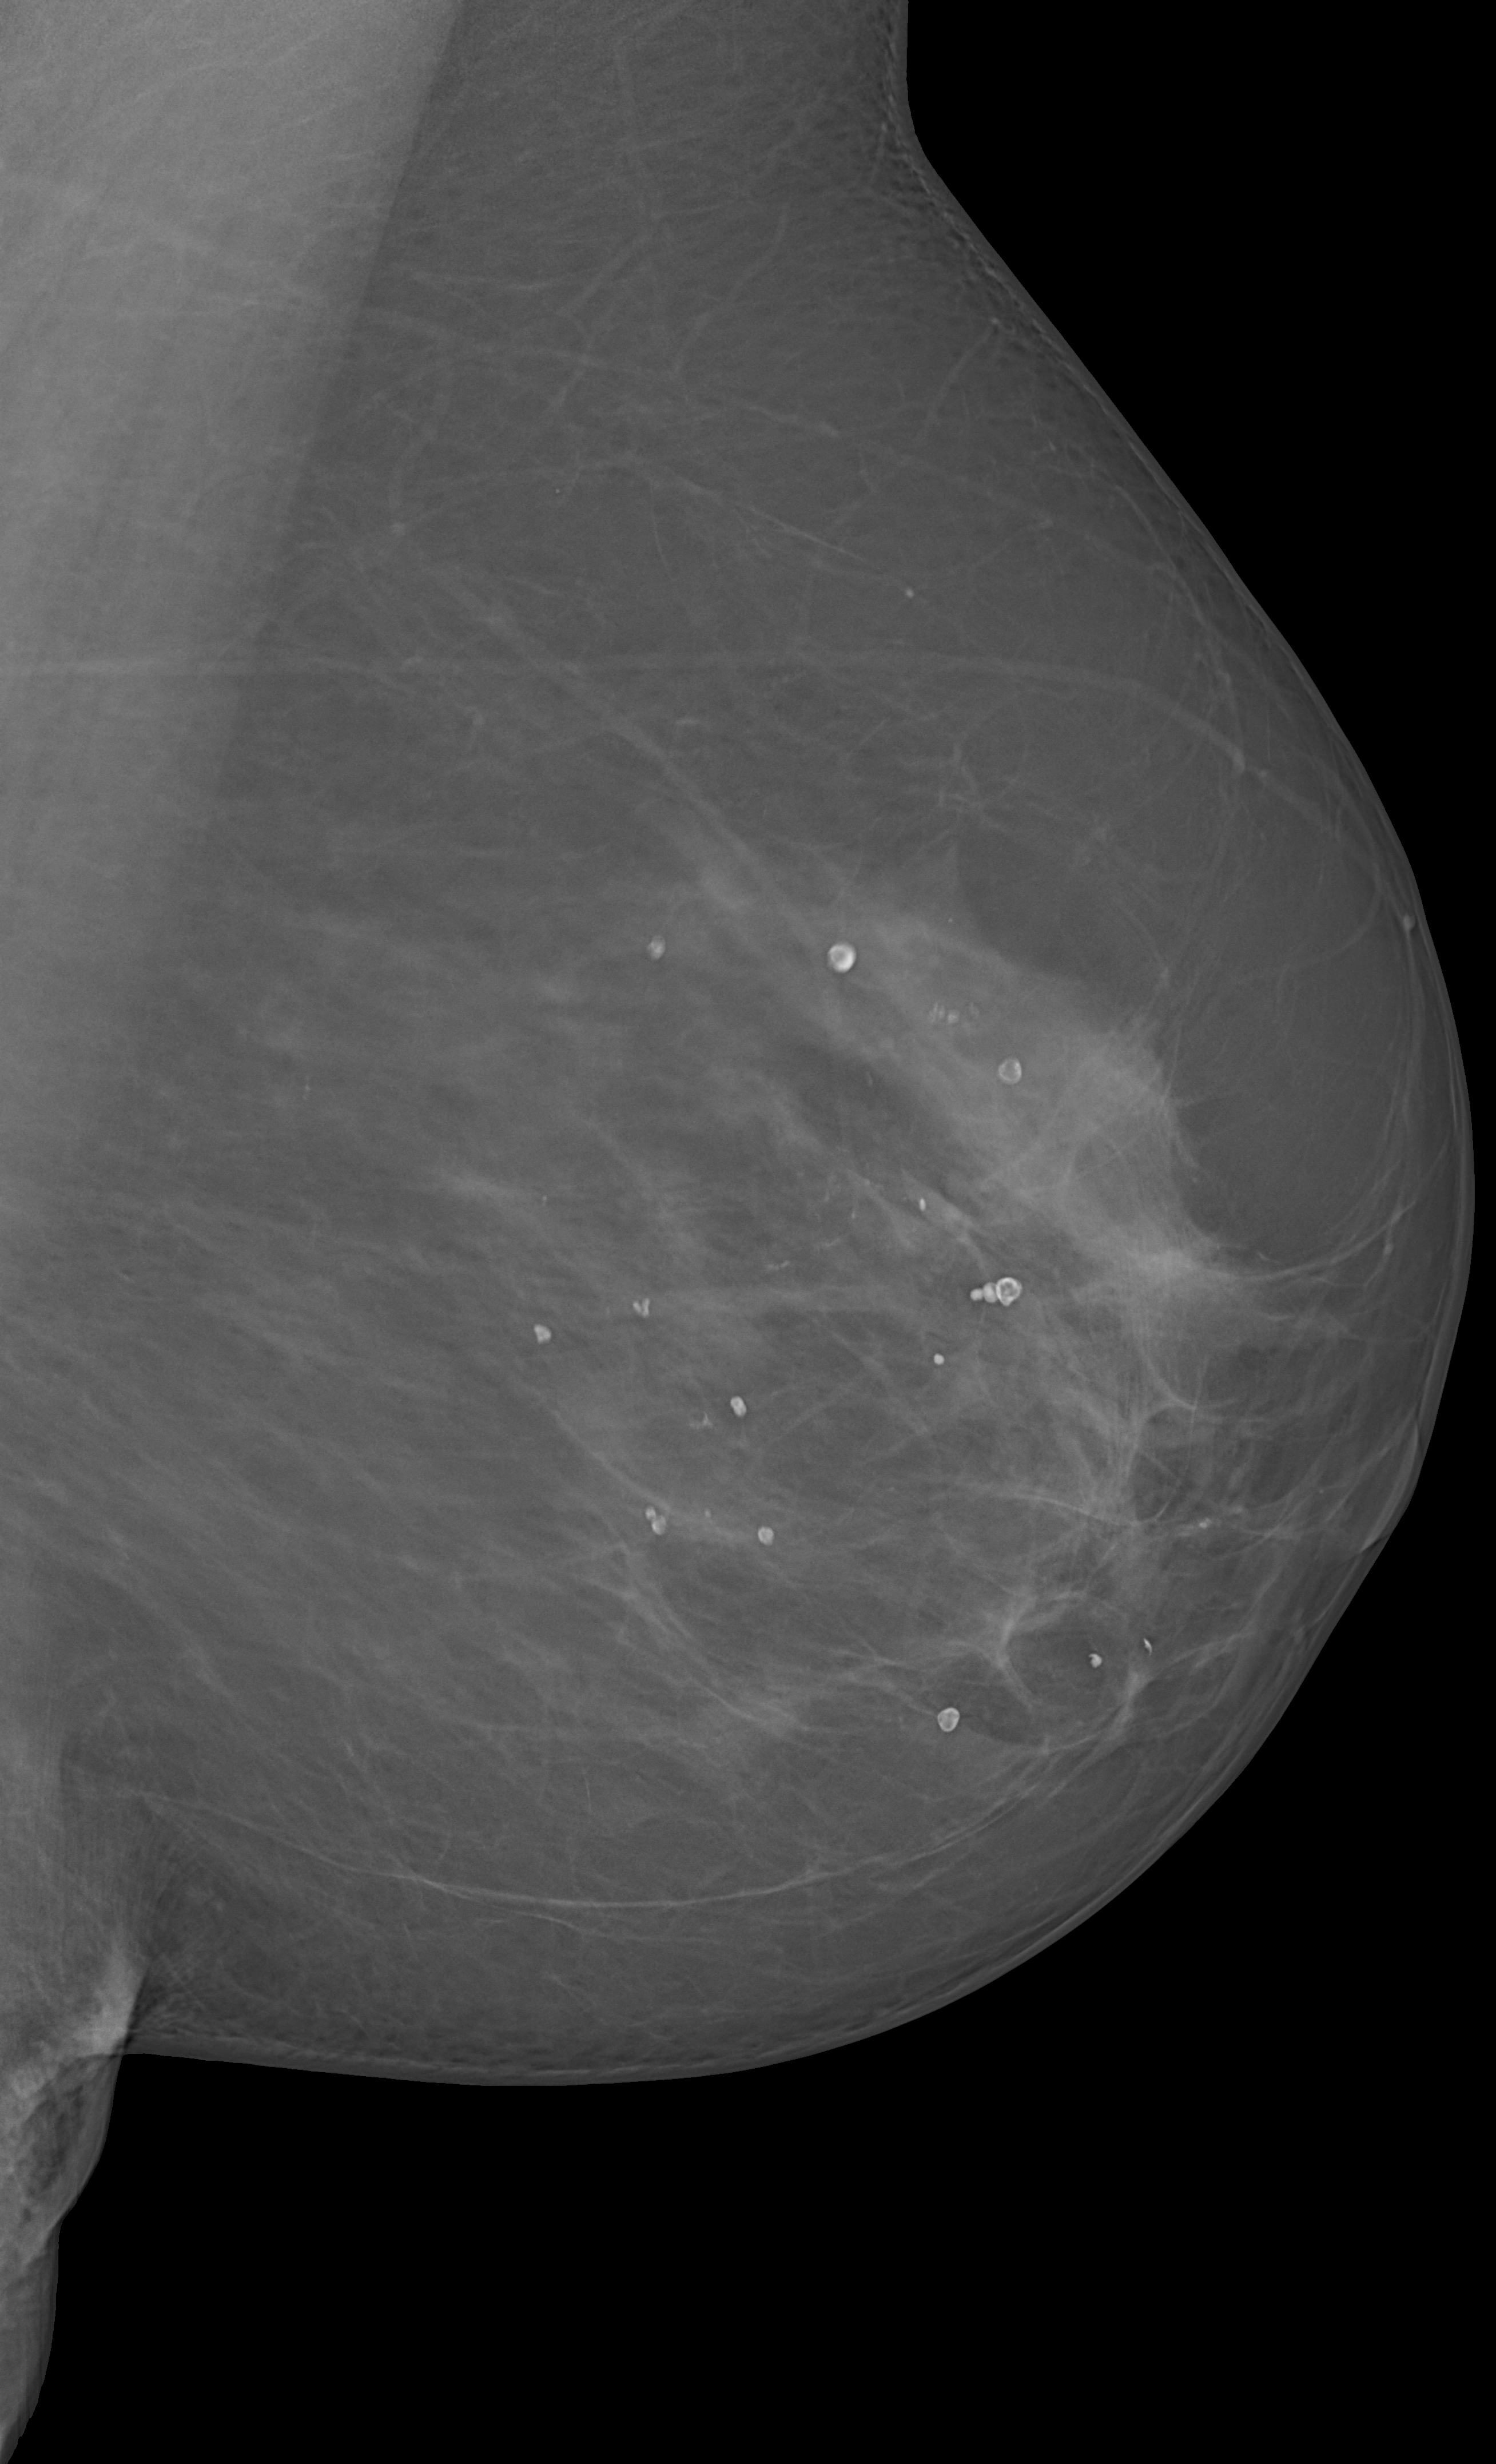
Mammogram of the left breast, mediolateral oblique (MLO) view.
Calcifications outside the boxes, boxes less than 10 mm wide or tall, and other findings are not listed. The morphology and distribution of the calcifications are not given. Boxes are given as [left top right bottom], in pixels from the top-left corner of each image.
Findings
Calcifications are marked in image 1 (one box): [745 995 989 1290].
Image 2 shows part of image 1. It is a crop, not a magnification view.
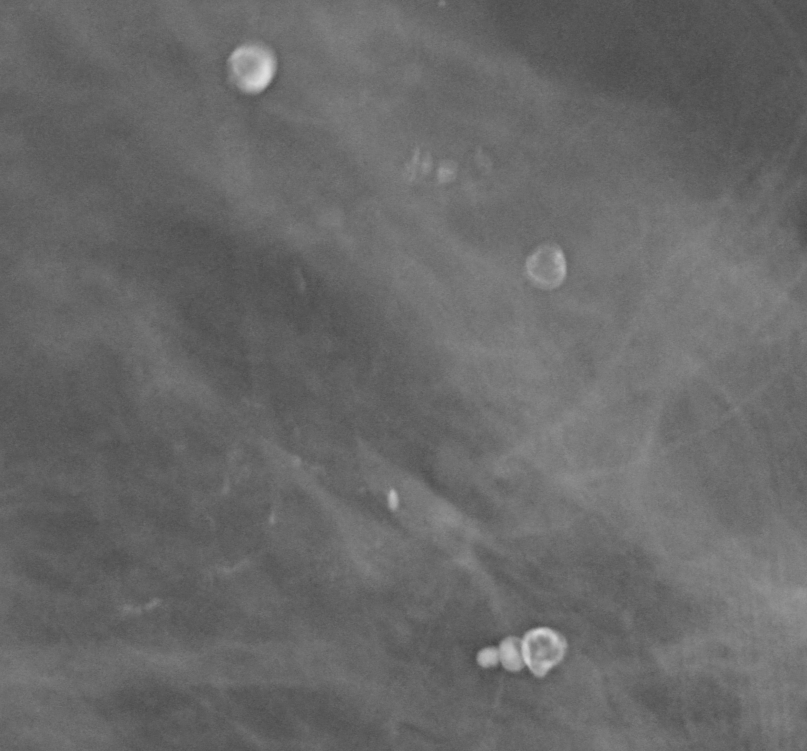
Marked in image 2: calcifications, at [83 134 510 650].